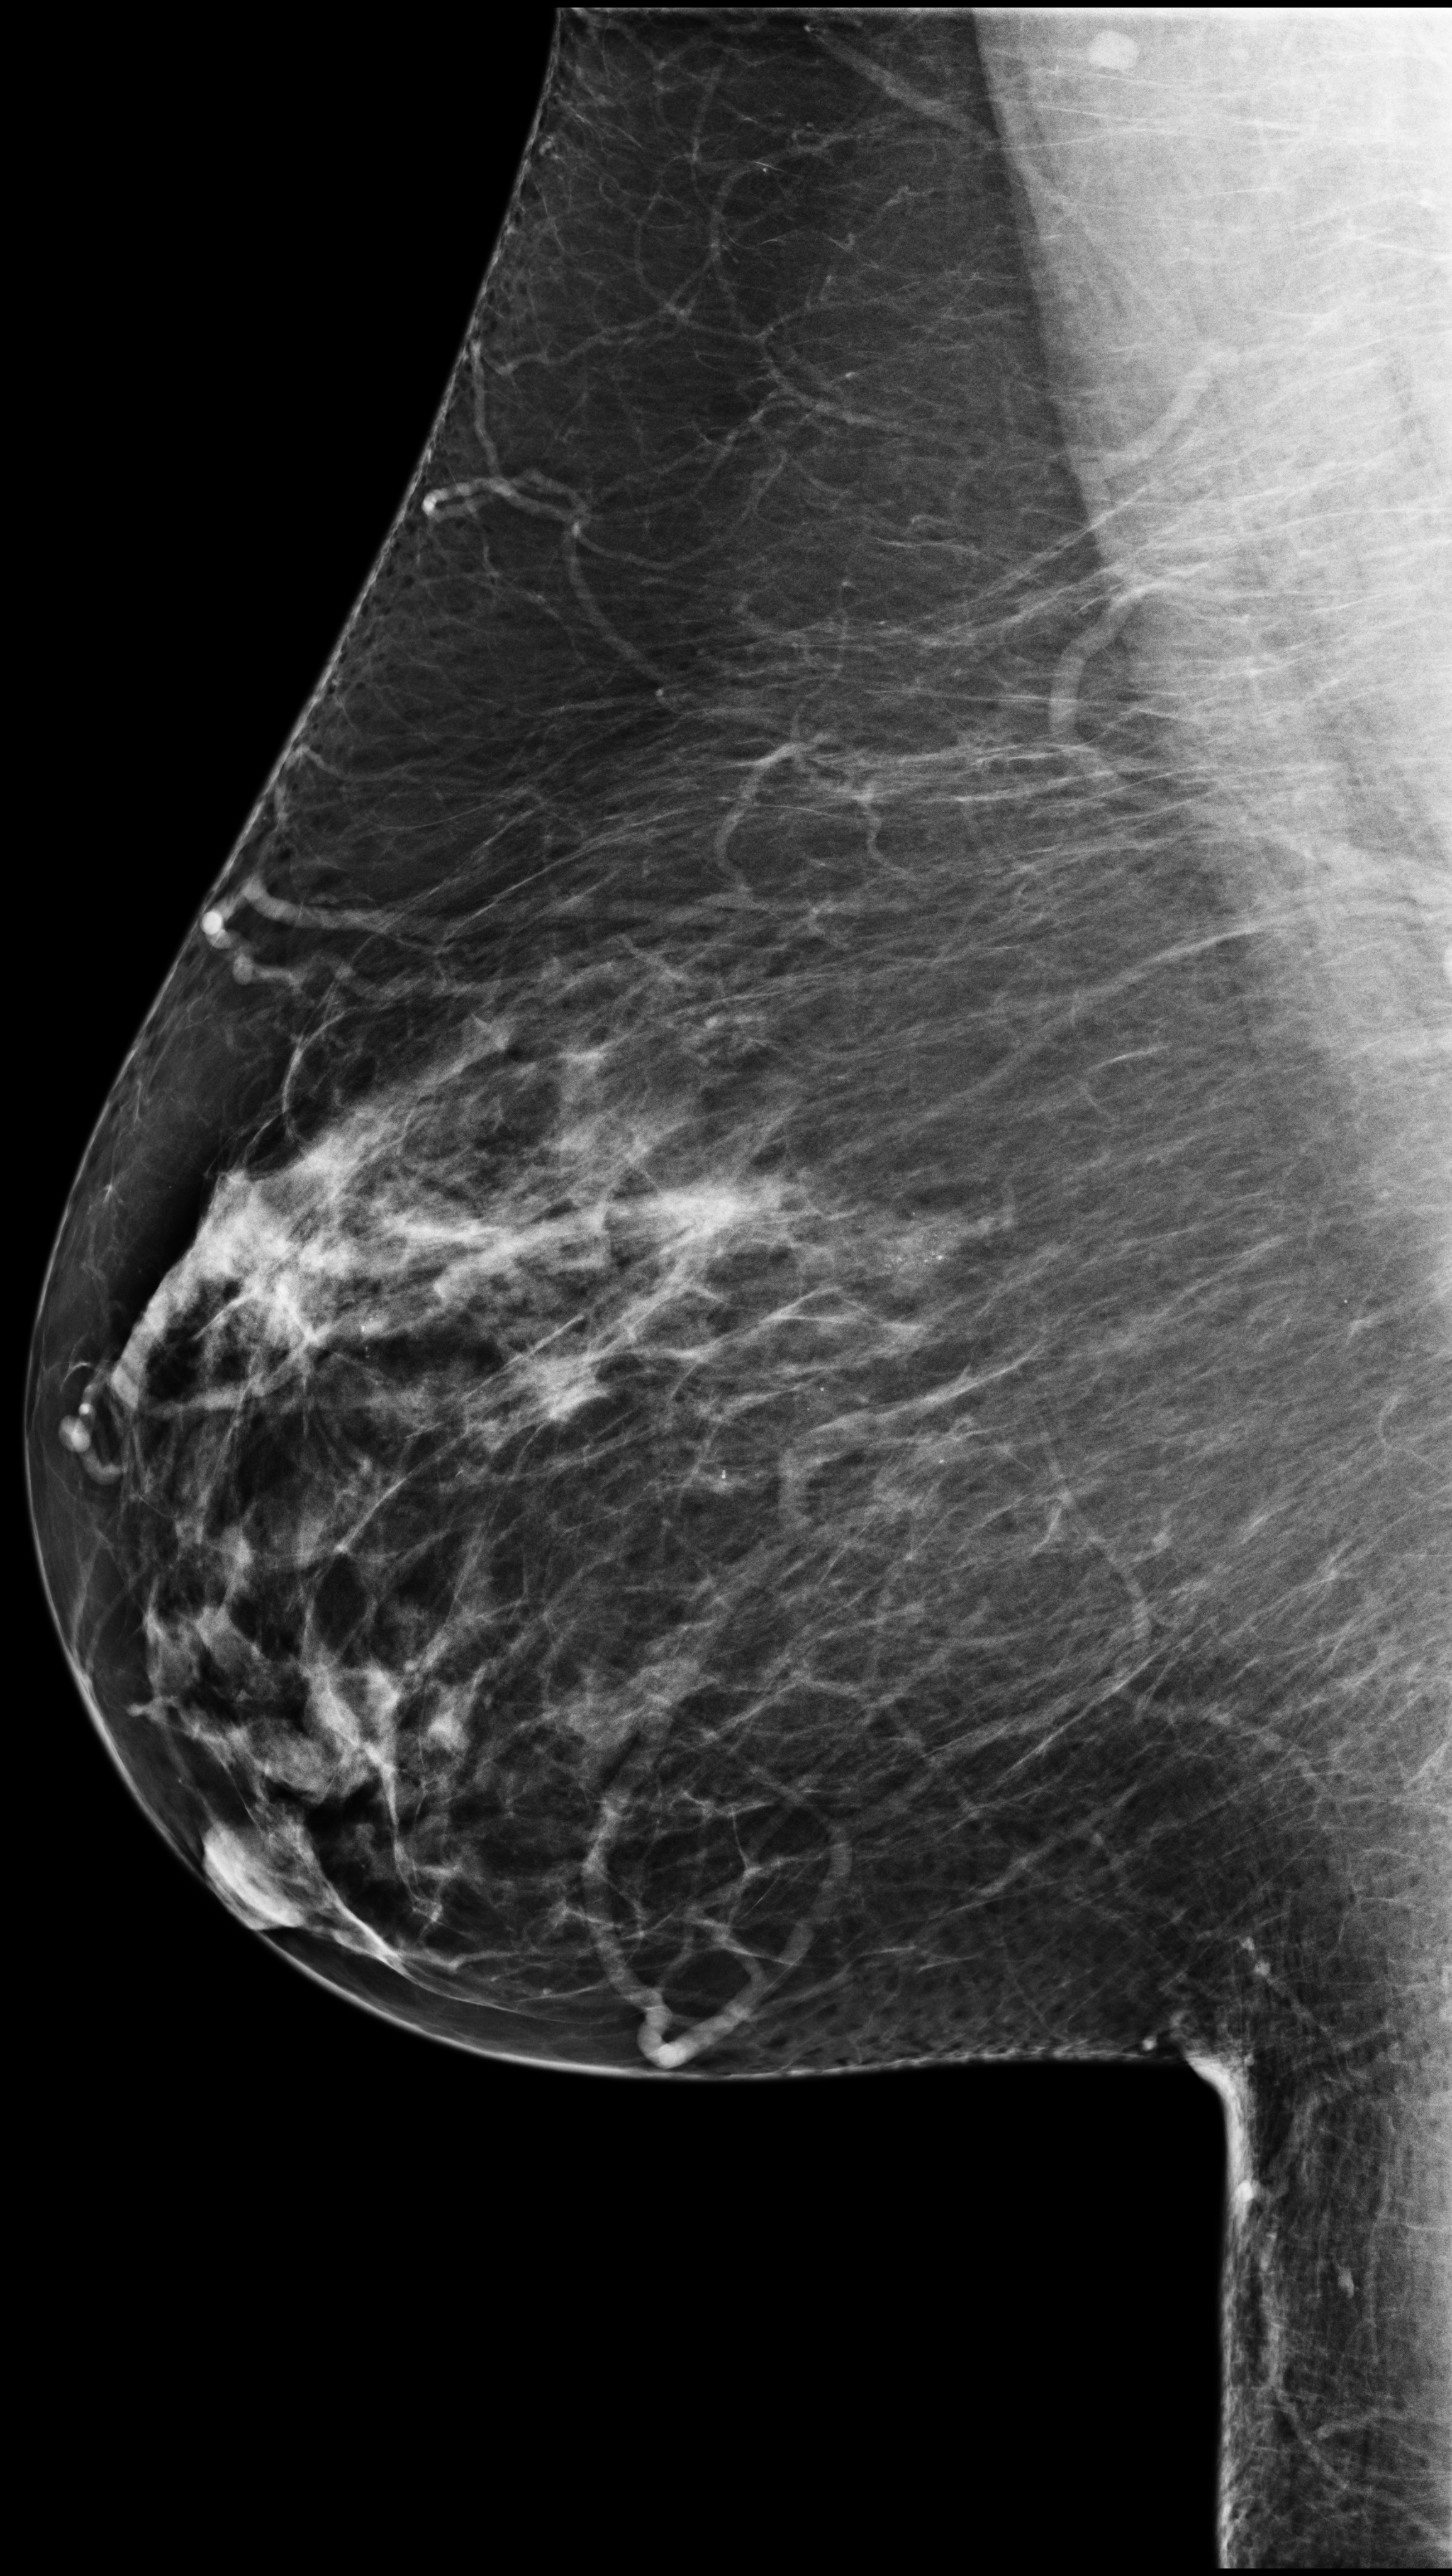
Right mediolateral oblique mammogram.
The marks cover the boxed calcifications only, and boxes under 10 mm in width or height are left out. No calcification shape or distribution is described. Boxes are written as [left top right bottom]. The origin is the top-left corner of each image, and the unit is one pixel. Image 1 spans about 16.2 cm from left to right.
Marked in image 1: calcifications, at [848 1189 990 1315].
Size of the box: about 16 x 14 mm (width x height).
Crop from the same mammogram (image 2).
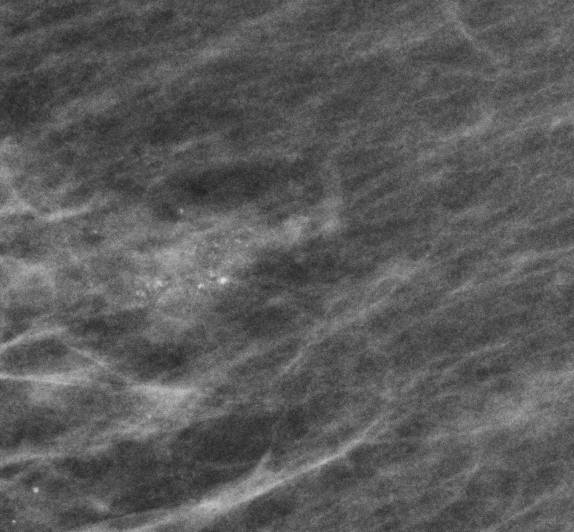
The marked calcifications lie within [77 171 303 372] in image 2.